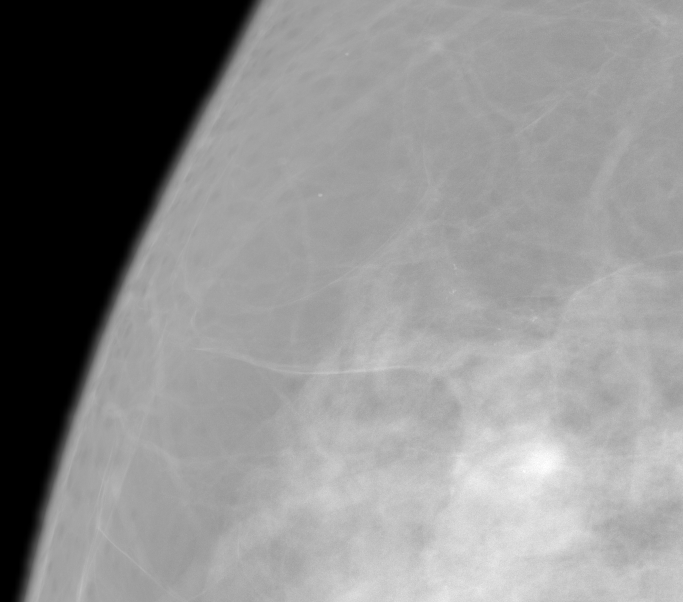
Part of a mammogram, cropped from the full view.
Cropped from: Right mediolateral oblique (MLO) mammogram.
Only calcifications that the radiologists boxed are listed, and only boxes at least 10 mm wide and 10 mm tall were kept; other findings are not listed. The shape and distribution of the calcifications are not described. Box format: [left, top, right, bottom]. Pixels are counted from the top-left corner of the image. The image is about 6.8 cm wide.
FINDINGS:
In the image, one box marks calcifications, at [420, 246, 622, 382].
The box measures about 20 x 14 mm (width x height).